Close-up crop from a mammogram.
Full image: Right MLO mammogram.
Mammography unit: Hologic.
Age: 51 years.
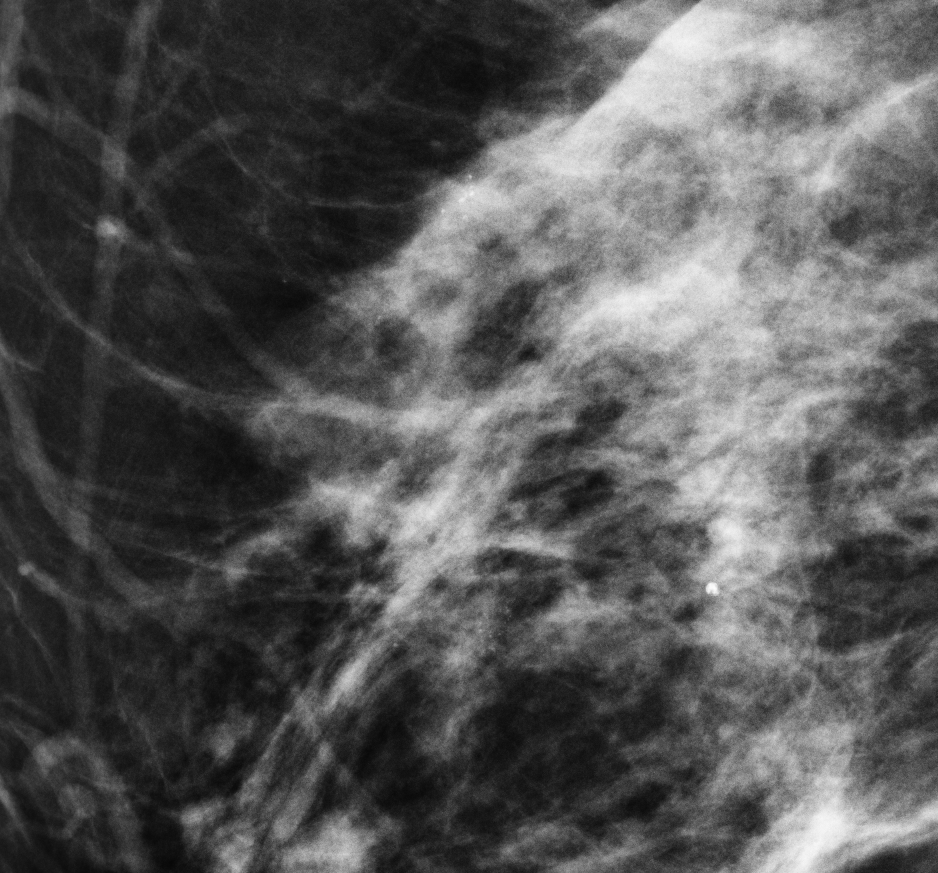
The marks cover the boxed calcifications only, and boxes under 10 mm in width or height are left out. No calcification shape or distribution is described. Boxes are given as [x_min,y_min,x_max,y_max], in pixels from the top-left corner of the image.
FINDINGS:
The radiologists marked microcalcifications: [365,126,531,274] and [389,528,552,685].